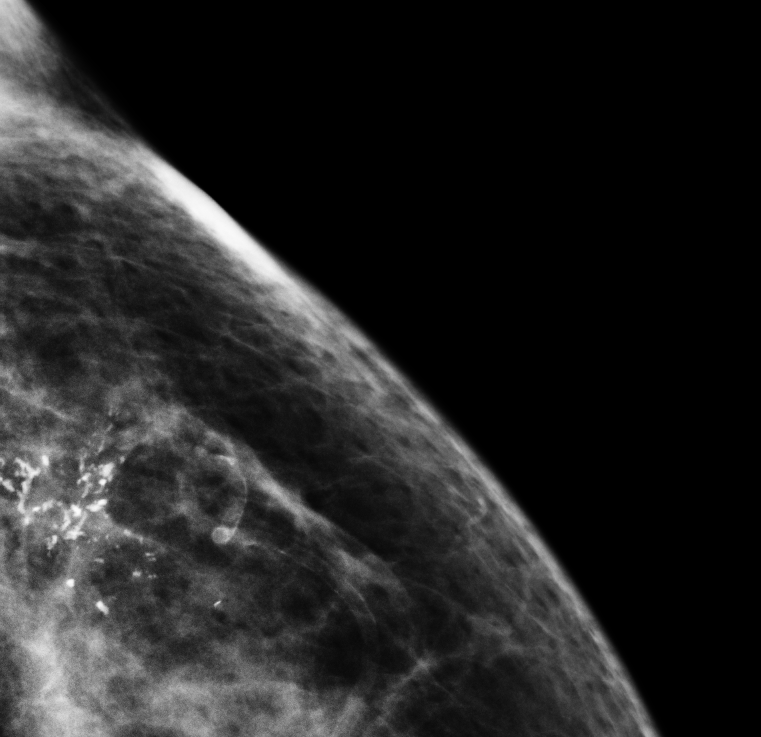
This image is cropped from a mammogram.
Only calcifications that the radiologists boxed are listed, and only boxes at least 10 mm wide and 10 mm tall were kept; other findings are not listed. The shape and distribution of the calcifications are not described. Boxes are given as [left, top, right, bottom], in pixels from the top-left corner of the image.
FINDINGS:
Microcalcifications are marked (one box): [9, 396, 173, 626].